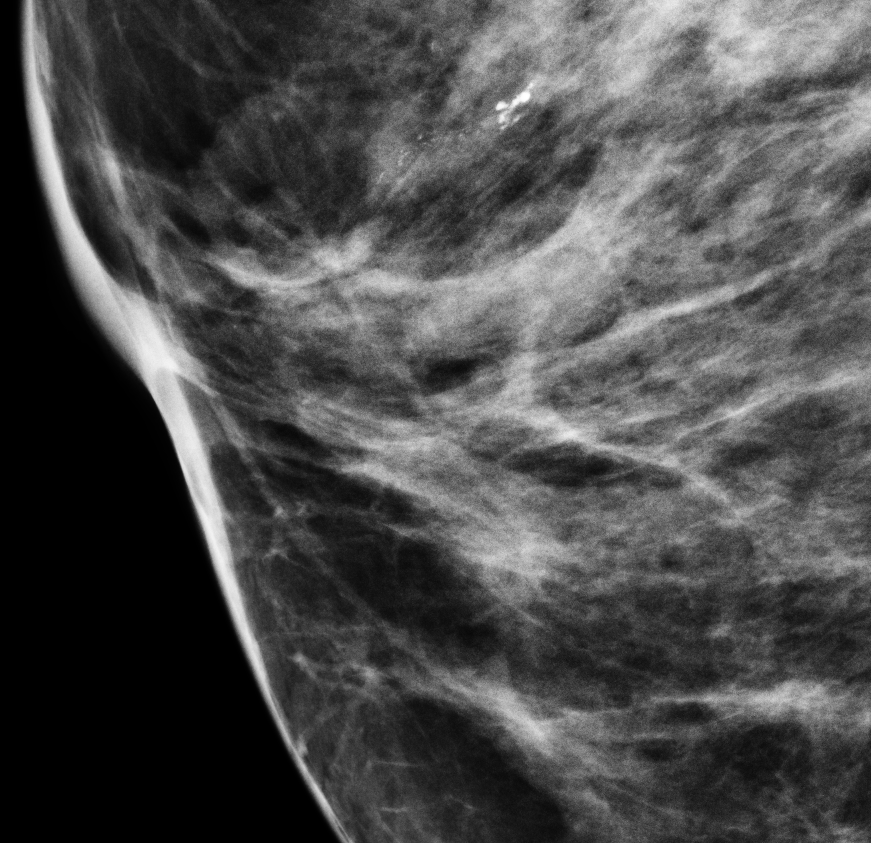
Cropped detail of a digital mammogram.
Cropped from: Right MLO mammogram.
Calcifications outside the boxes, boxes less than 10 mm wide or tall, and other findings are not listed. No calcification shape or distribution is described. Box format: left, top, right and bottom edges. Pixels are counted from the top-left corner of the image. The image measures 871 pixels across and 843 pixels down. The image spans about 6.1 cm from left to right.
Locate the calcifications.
Marked: calcifications, at {"left": 354, "top": 75, "right": 581, "bottom": 230}.
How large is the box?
Size of the box: about 16 x 11 mm (width x height).